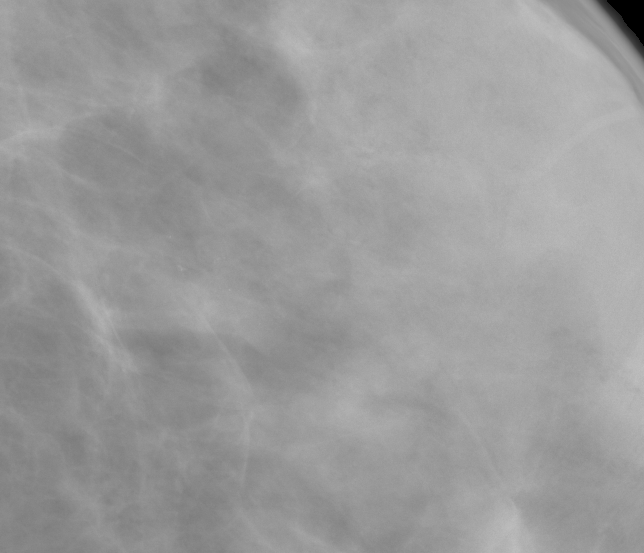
Part of a mammogram, cropped from the full view.
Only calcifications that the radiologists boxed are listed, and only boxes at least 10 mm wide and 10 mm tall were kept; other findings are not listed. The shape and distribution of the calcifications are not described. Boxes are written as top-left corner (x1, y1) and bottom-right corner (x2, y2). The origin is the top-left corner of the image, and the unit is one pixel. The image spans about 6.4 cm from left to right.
Calcifications are marked (one box): {"x1": 140, "y1": 223, "x2": 271, "y2": 326}.
The box measures about 13 x 10 mm (width x height).